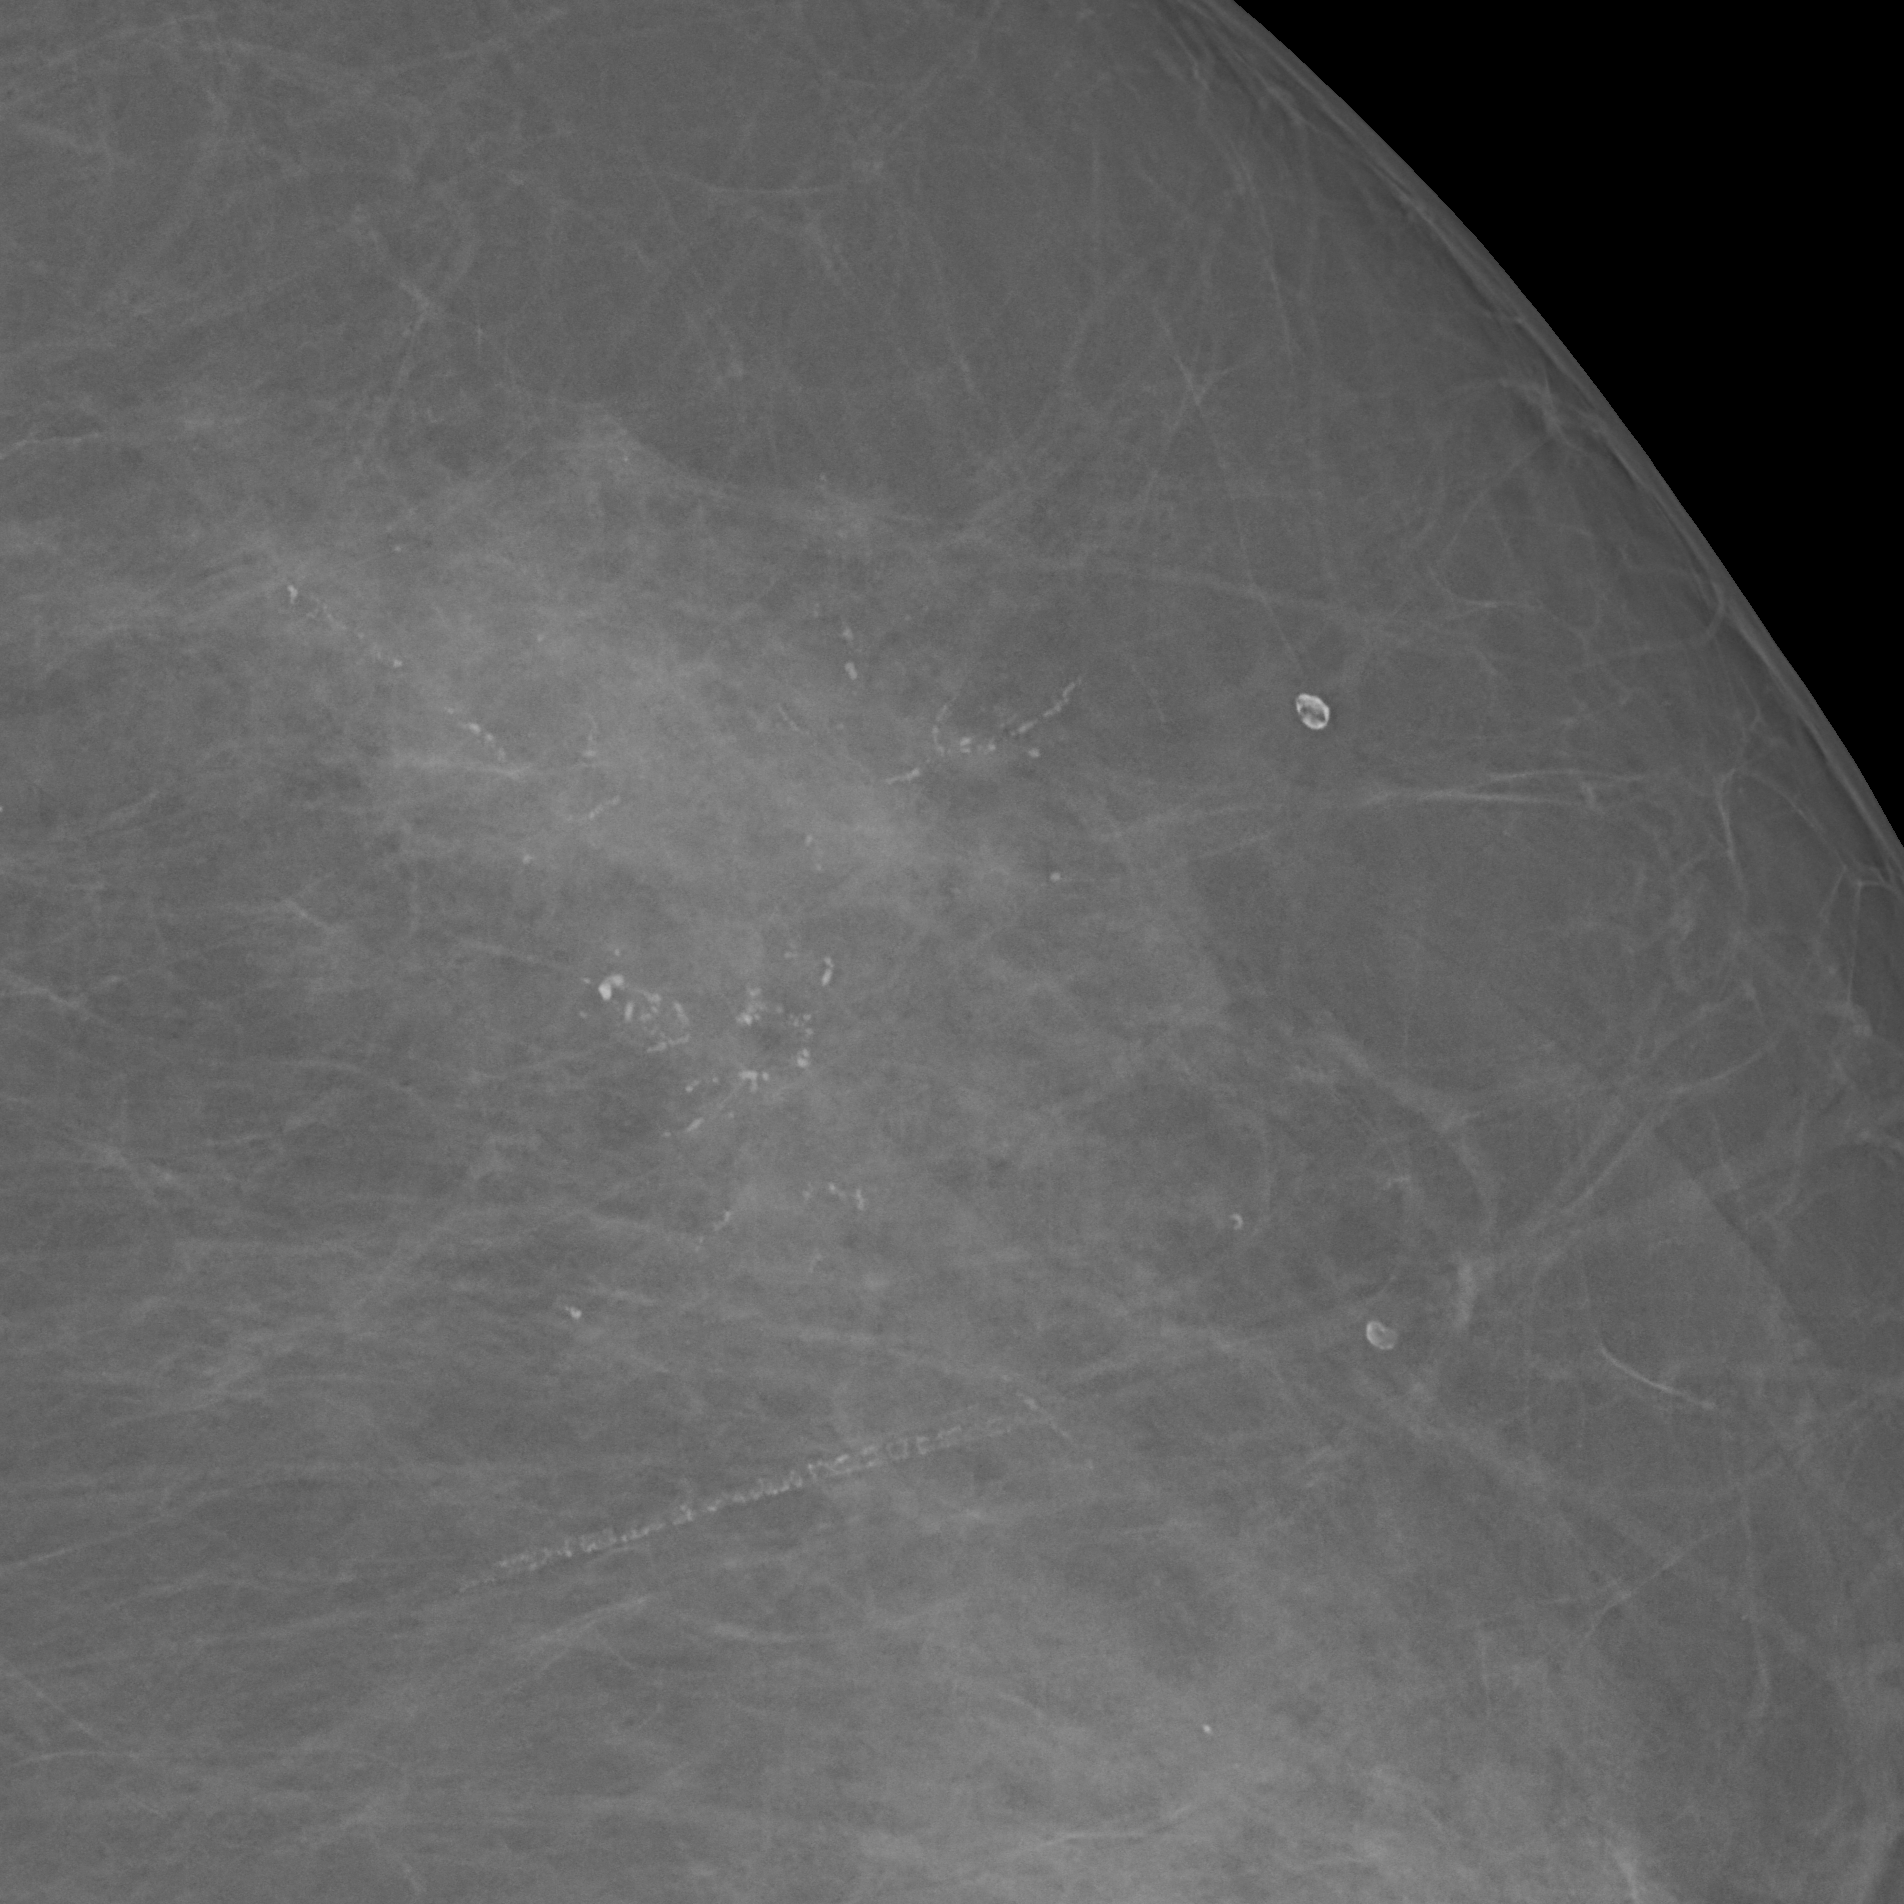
This image is cropped from a mammogram.
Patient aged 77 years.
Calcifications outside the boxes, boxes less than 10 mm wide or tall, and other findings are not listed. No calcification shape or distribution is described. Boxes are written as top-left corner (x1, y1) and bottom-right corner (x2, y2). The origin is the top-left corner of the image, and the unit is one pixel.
In the image, one box marks calcifications, at {"x1": 209, "y1": 514, "x2": 1143, "y2": 1340}.